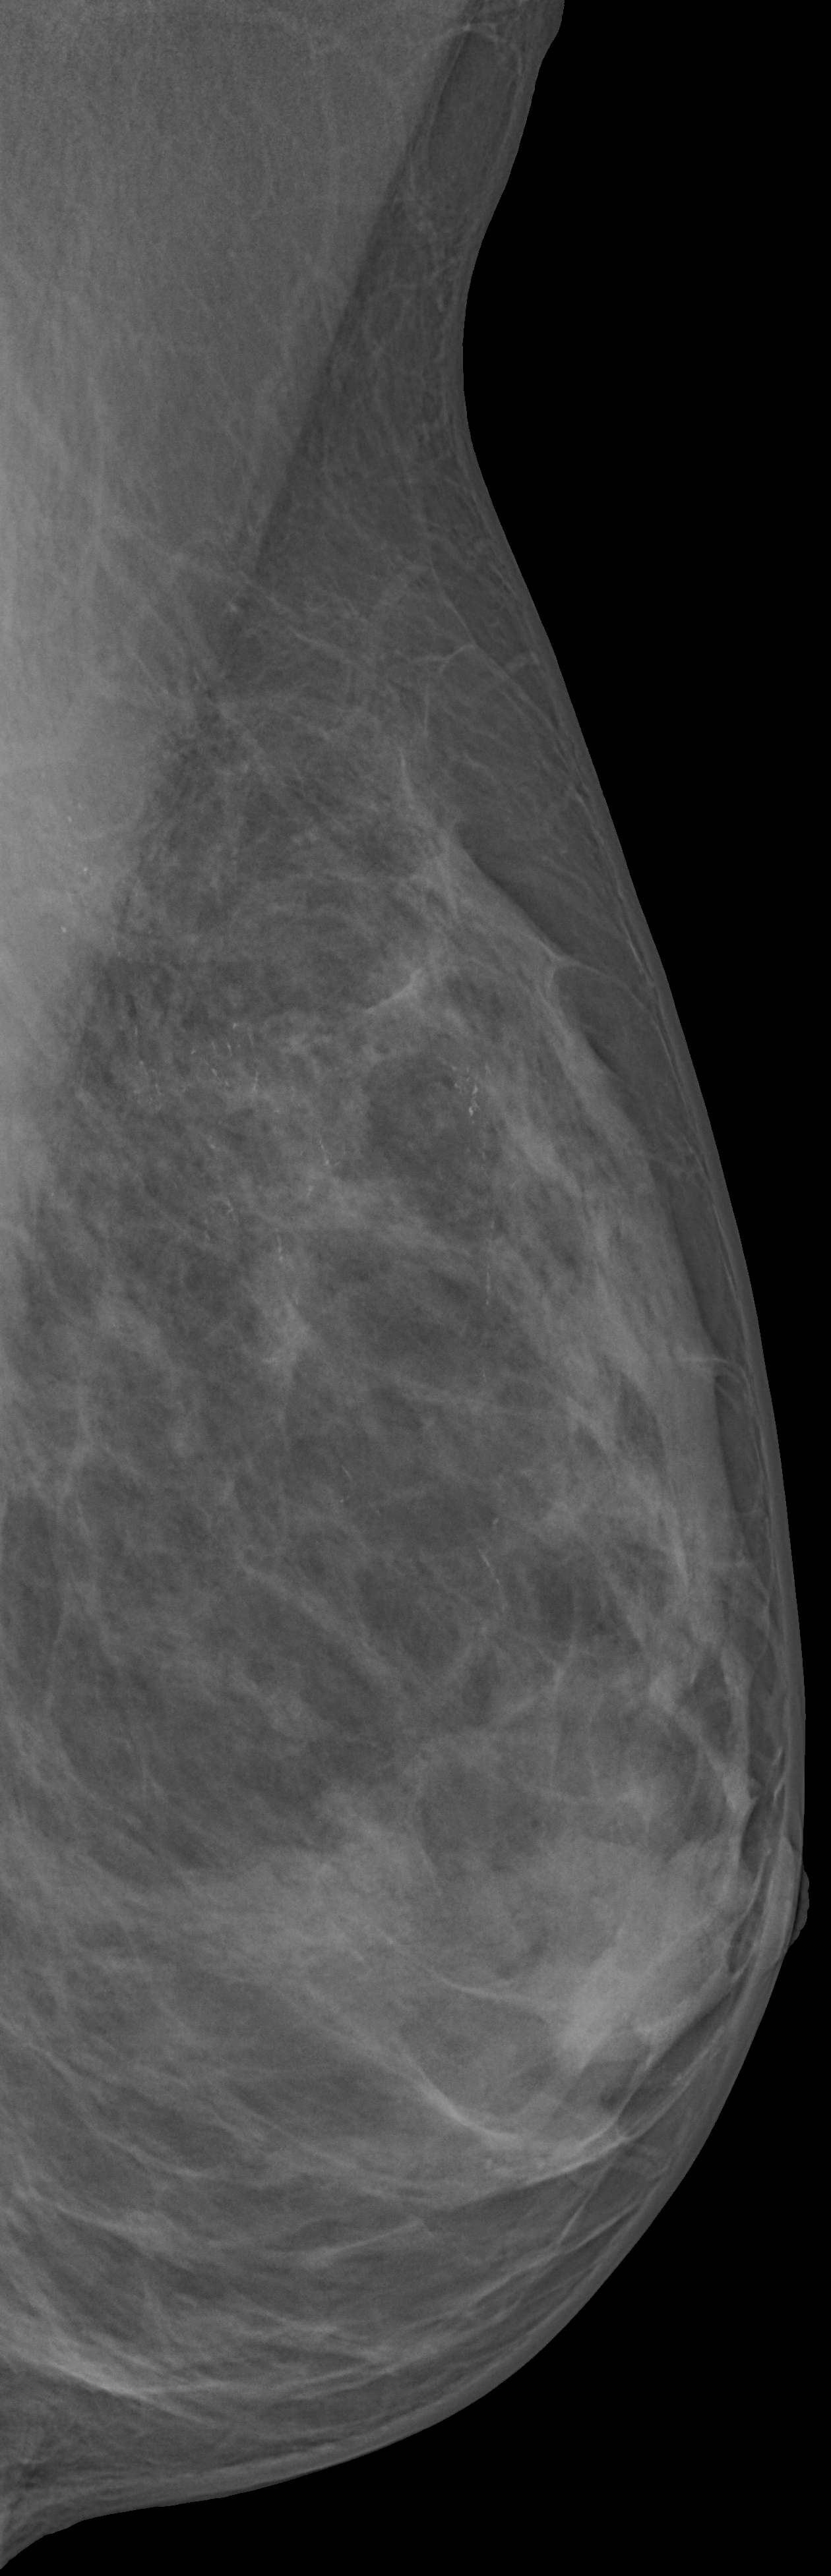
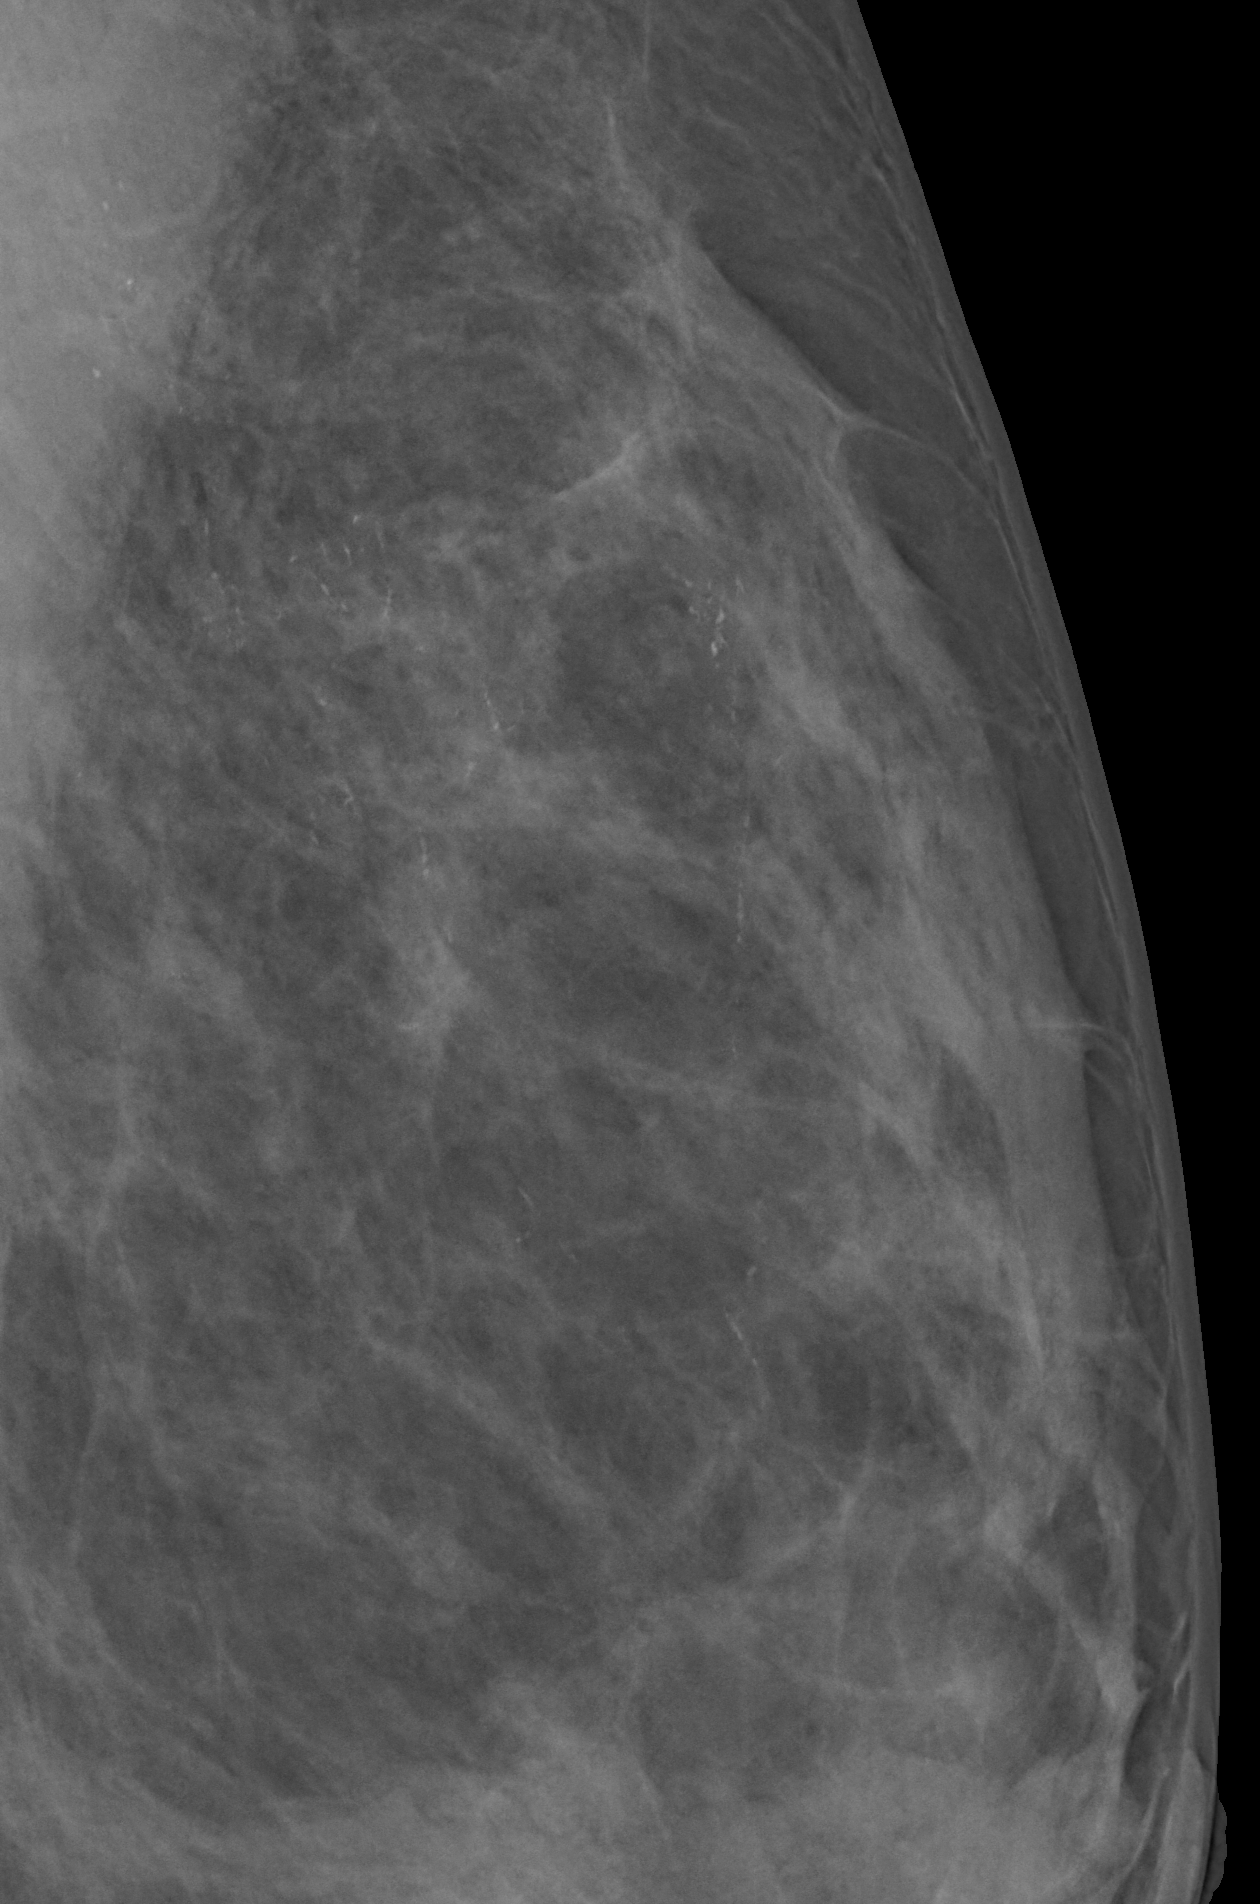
Mammogram of the left breast, mediolateral oblique view.
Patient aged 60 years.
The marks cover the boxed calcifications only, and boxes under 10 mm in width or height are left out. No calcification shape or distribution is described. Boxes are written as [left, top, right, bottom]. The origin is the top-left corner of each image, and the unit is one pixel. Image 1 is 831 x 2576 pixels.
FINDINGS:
Microcalcifications are marked in image 1 (one box): [25, 782, 524, 1624].
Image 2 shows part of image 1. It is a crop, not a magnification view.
In image 2, one box marks microcalcifications, at [38, 149, 794, 1426].